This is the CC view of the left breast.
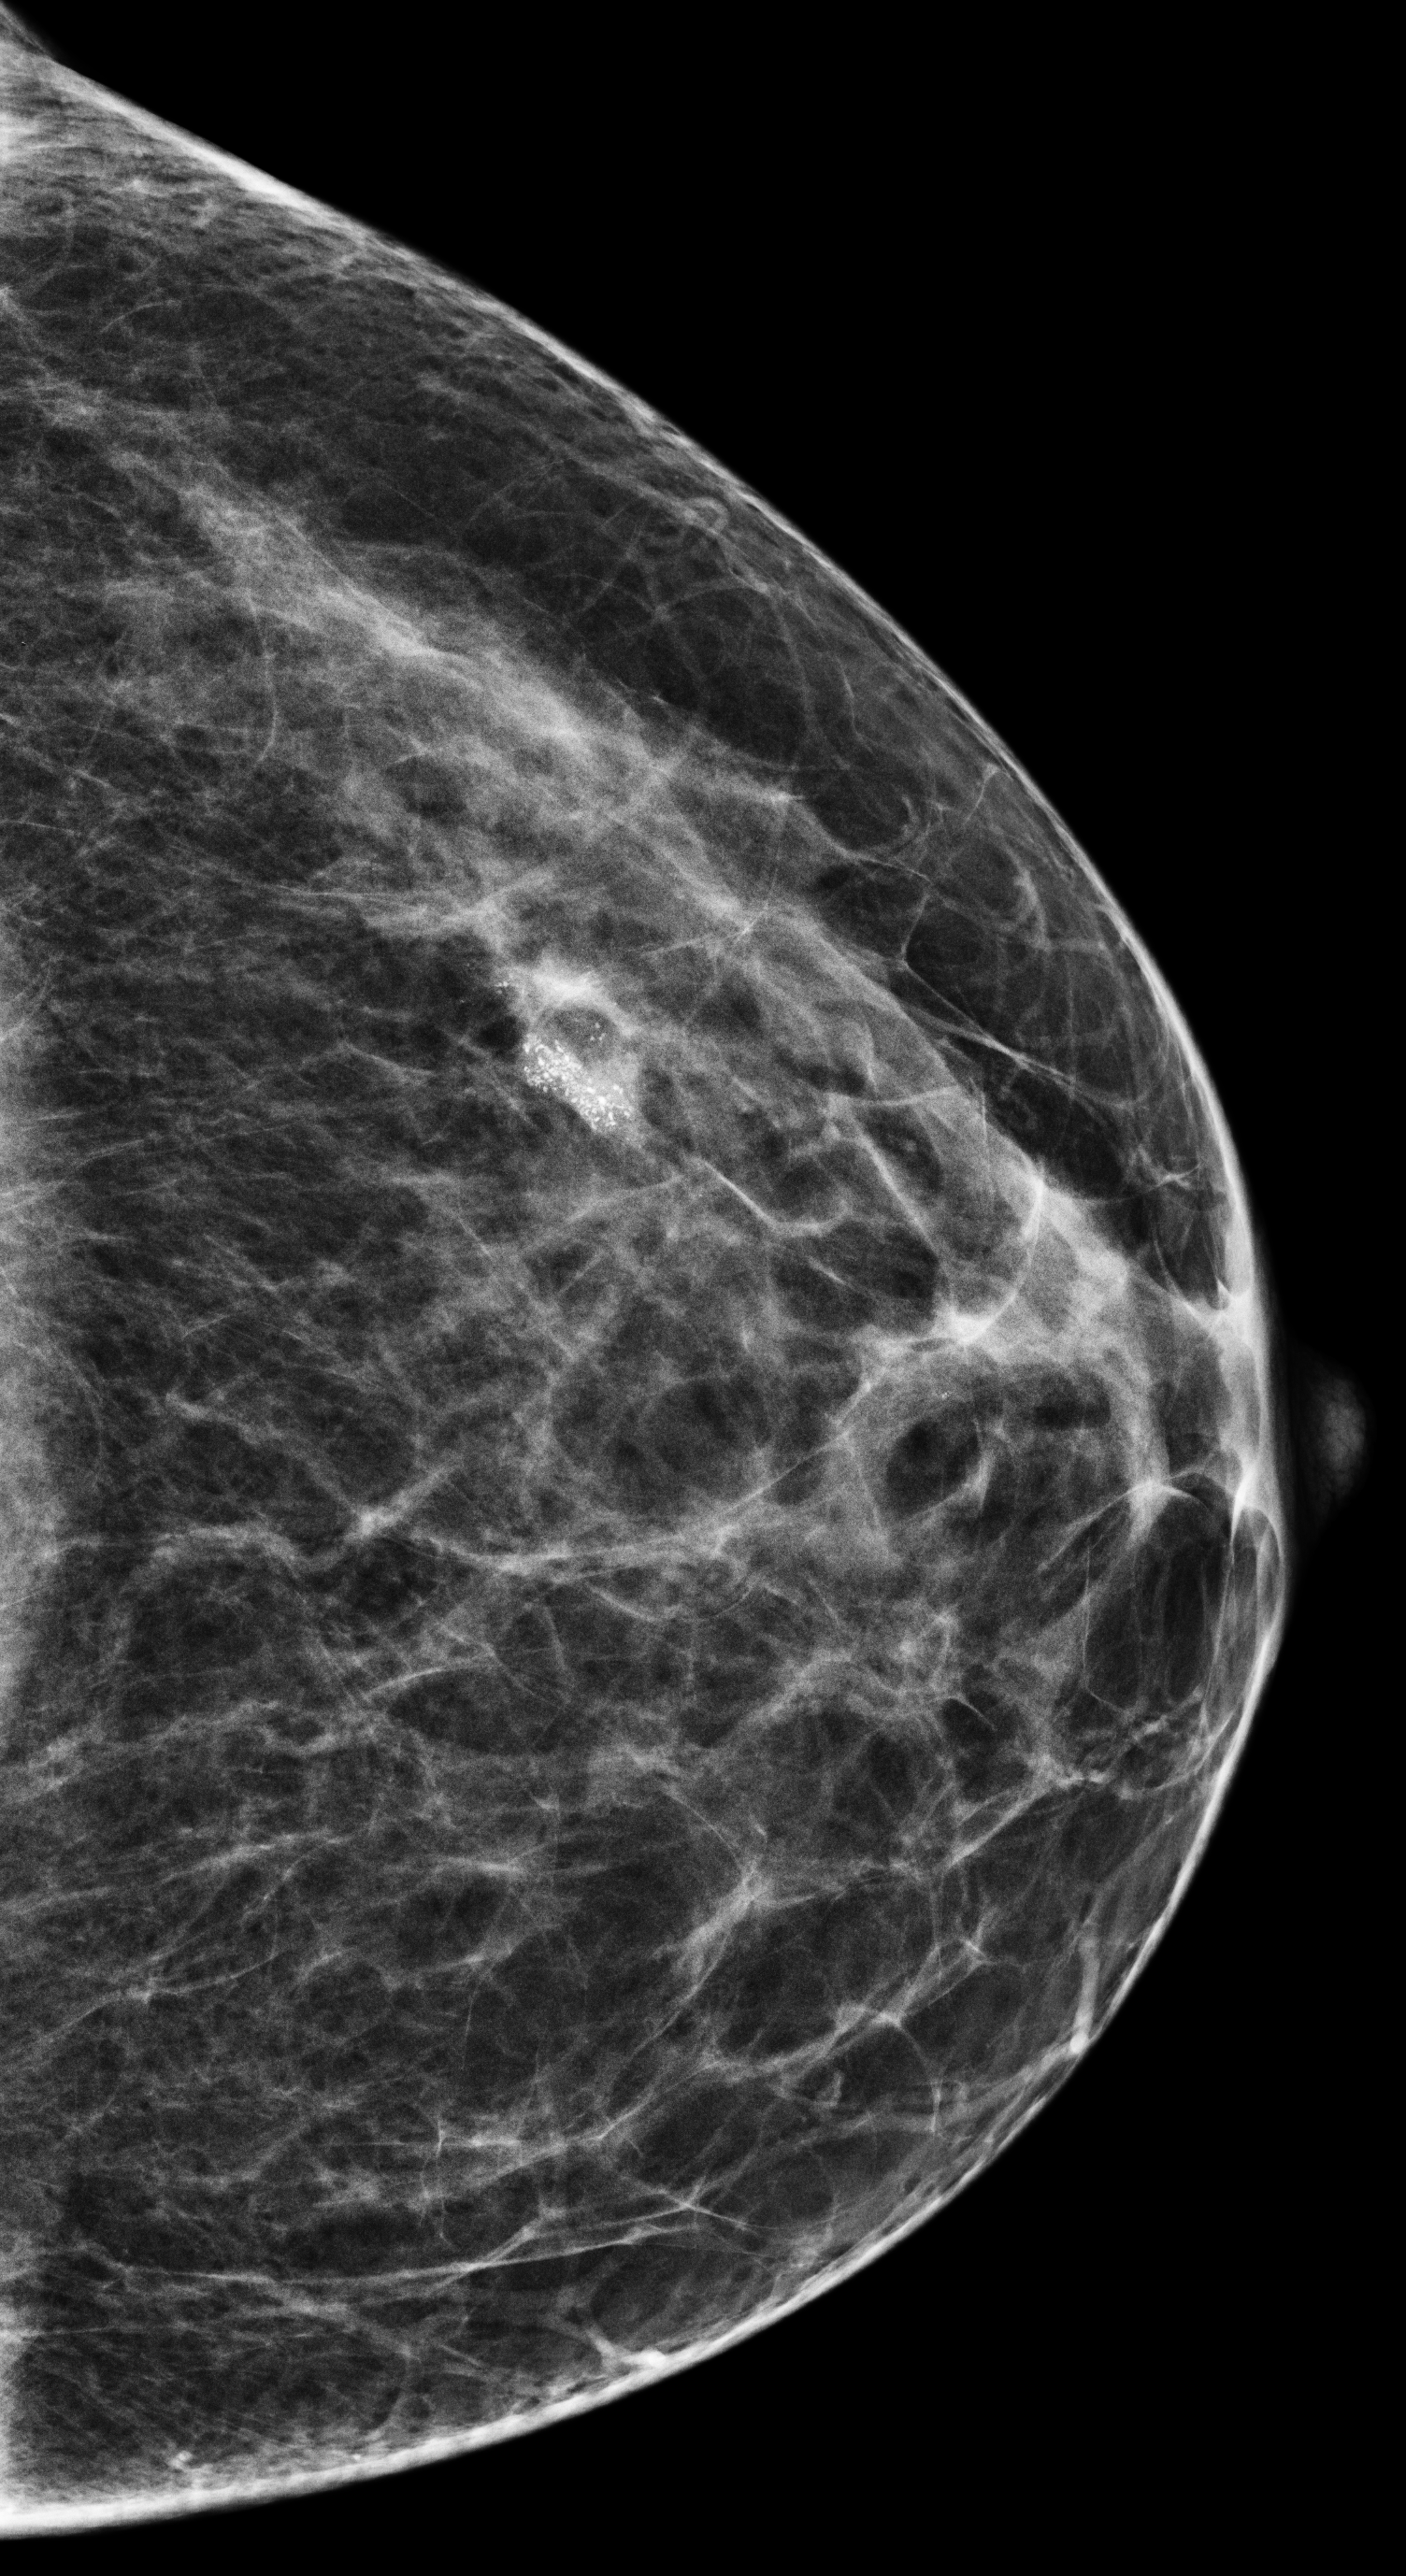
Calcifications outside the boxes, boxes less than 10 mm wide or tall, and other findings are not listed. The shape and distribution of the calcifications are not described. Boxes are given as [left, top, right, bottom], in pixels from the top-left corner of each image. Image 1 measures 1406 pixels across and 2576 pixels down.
{"image": 1, "finding": "microcalcifications", "boxes": [[489, 1005, 667, 1165]]}
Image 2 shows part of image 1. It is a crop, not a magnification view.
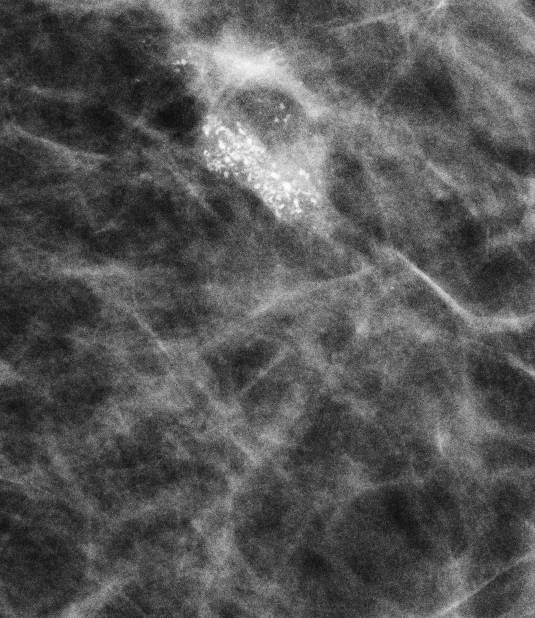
{"image": 2, "finding": "microcalcifications", "boxes": [[166, 84, 356, 255]]}